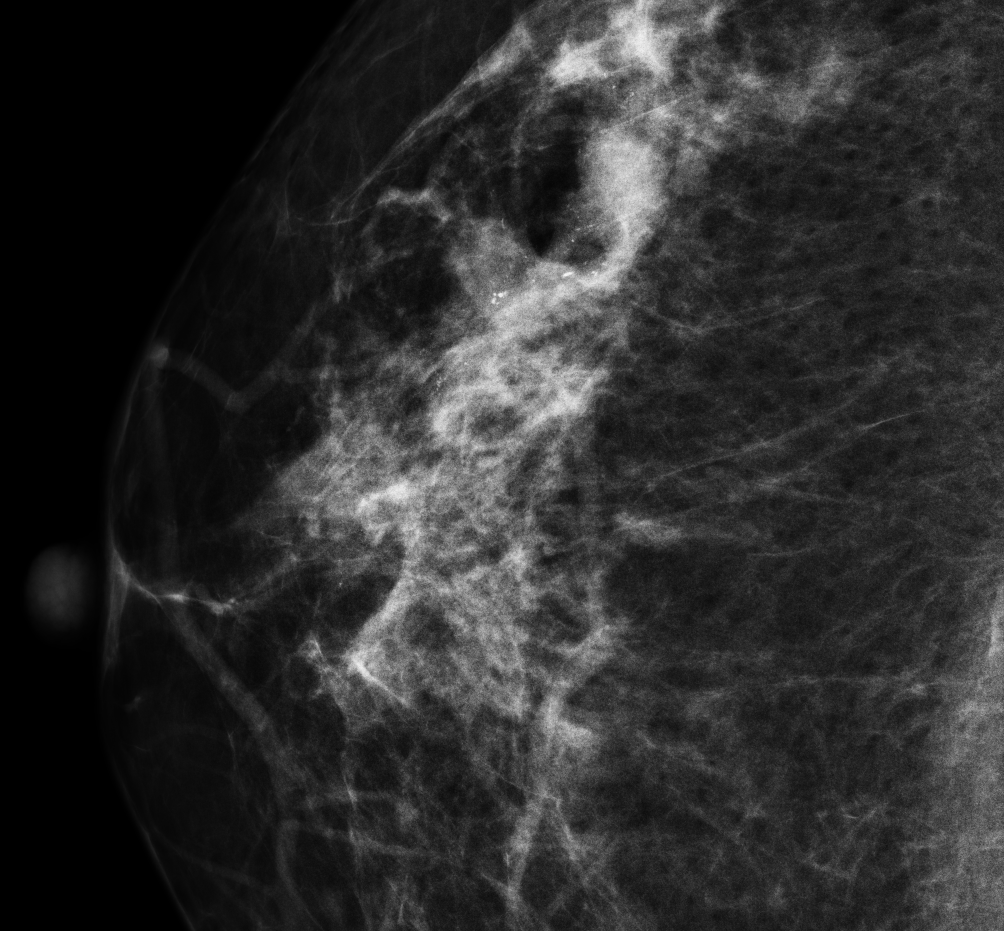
Part of a mammogram, cropped from the full view.
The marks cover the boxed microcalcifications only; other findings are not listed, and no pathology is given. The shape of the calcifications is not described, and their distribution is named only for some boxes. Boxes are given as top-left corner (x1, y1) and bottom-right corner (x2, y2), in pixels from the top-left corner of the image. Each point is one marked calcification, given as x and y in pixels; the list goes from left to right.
In the image, one box marks microcalcifications, at (x1=476, y1=62, x2=688, y2=324).
17 individual microcalcifications are marked: (x=493, y=301), (x=494, y=294), (x=501, y=294), (x=503, y=226), (x=525, y=257), (x=533, y=280), (x=566, y=274), (x=572, y=240), (x=578, y=217), (x=578, y=229), (x=585, y=263), (x=590, y=225), (x=595, y=273), (x=604, y=74), (x=604, y=264), (x=613, y=87), (x=632, y=93).